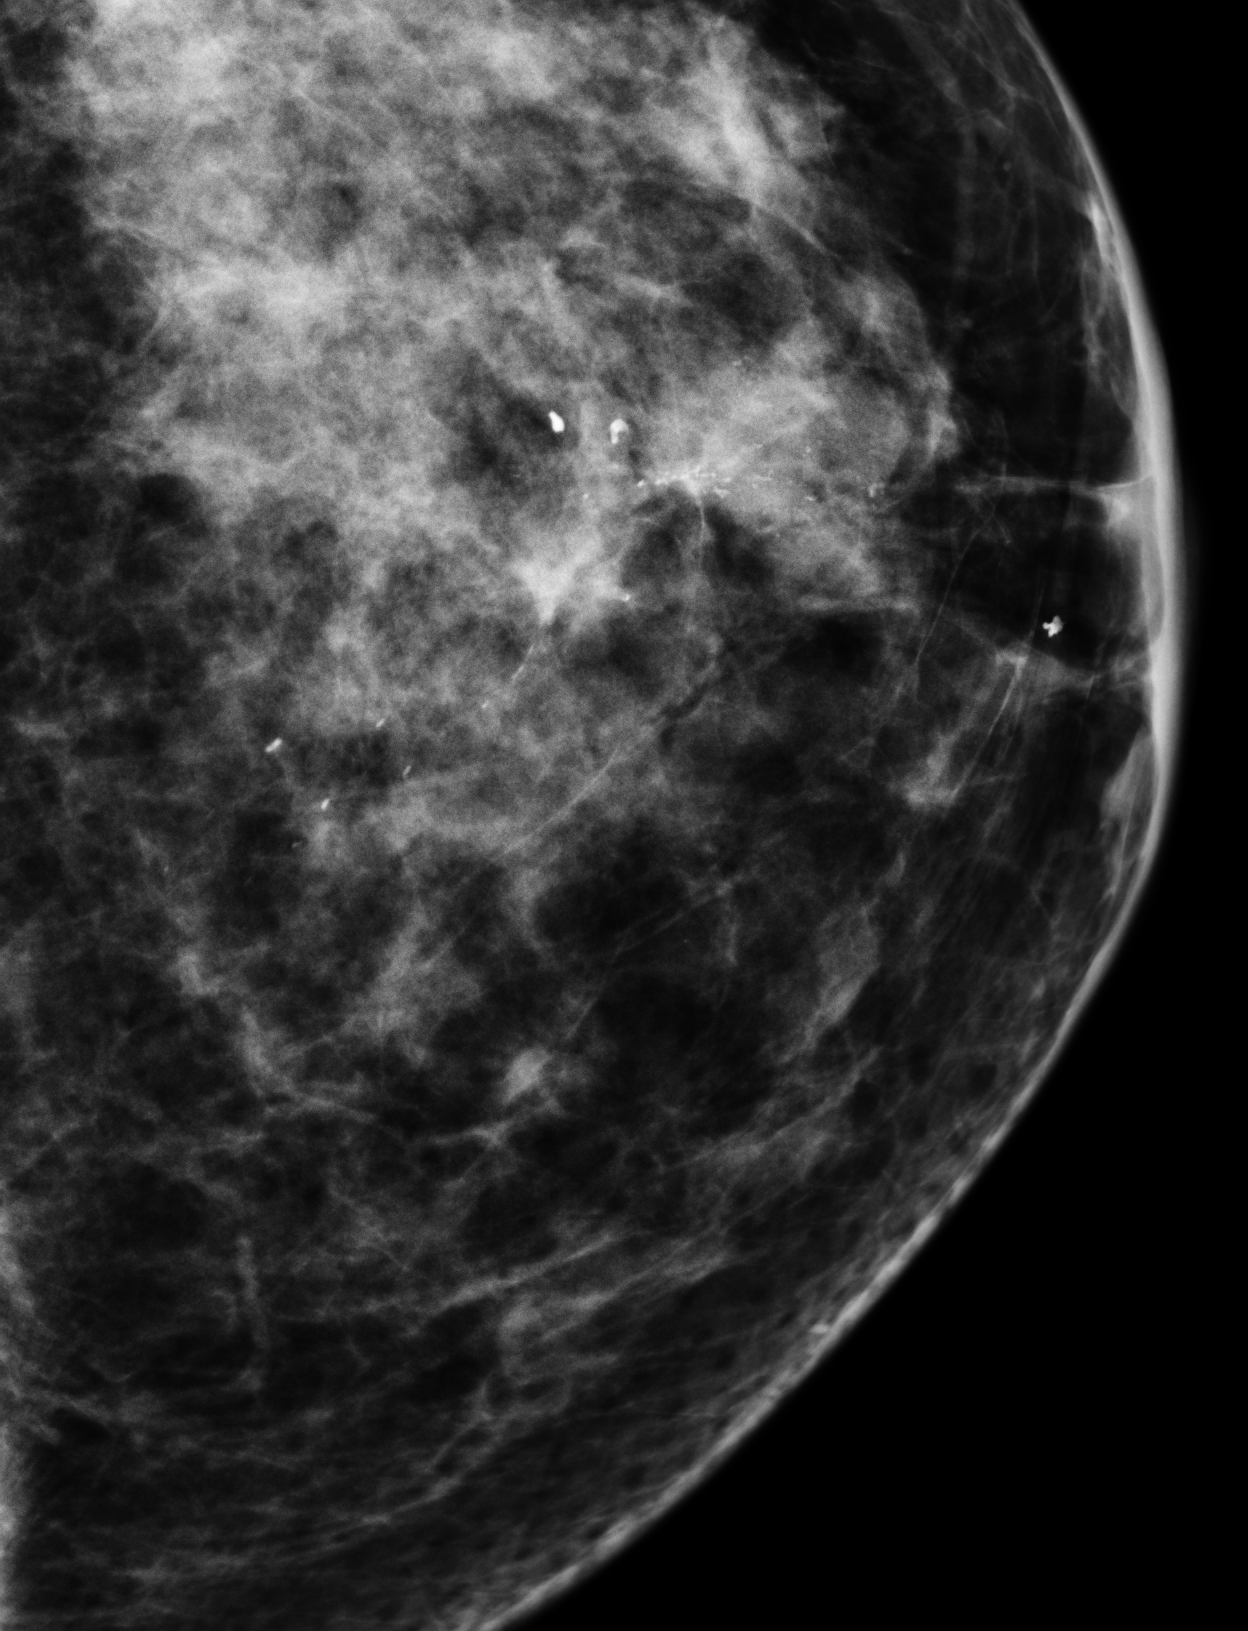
Cropped detail of a digital mammogram.
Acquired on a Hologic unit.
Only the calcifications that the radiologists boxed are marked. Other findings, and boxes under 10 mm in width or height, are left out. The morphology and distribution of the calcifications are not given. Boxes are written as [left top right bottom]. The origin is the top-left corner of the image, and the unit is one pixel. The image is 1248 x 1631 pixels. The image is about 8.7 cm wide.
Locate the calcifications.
The radiologists marked microcalcifications: [422 329 915 687].
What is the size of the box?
The box measures about 35 x 25 mm (width x height).